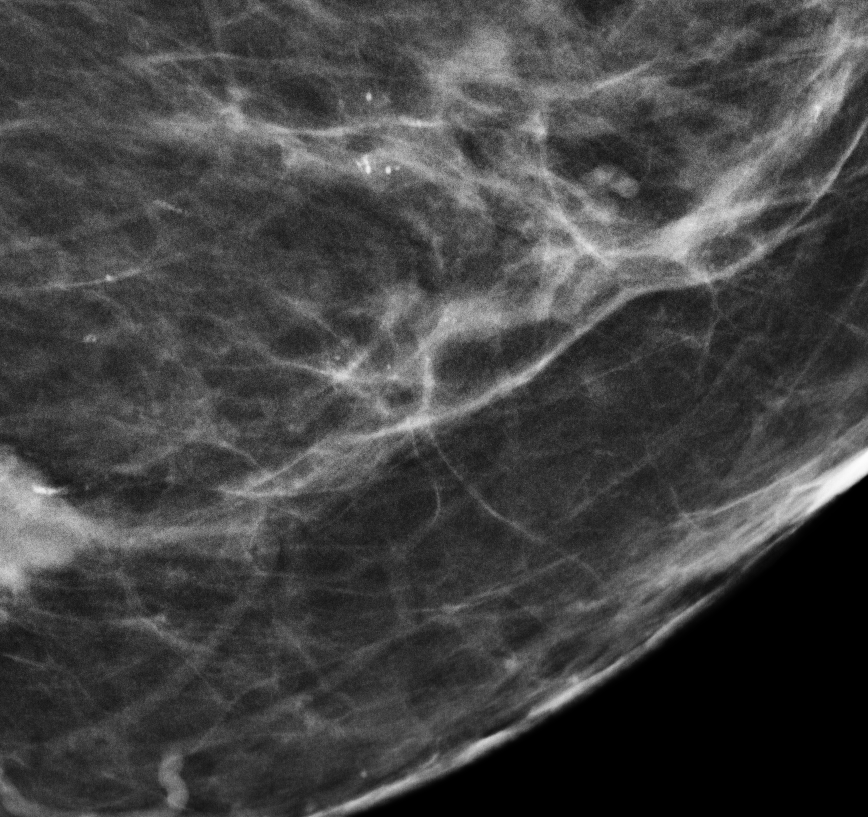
Close-up crop from a mammogram.
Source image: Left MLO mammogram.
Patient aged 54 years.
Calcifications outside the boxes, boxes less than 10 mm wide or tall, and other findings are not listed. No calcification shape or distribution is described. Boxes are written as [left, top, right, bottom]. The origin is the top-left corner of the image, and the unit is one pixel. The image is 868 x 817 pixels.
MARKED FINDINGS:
Marked: calcifications, at [300, 53, 462, 232].